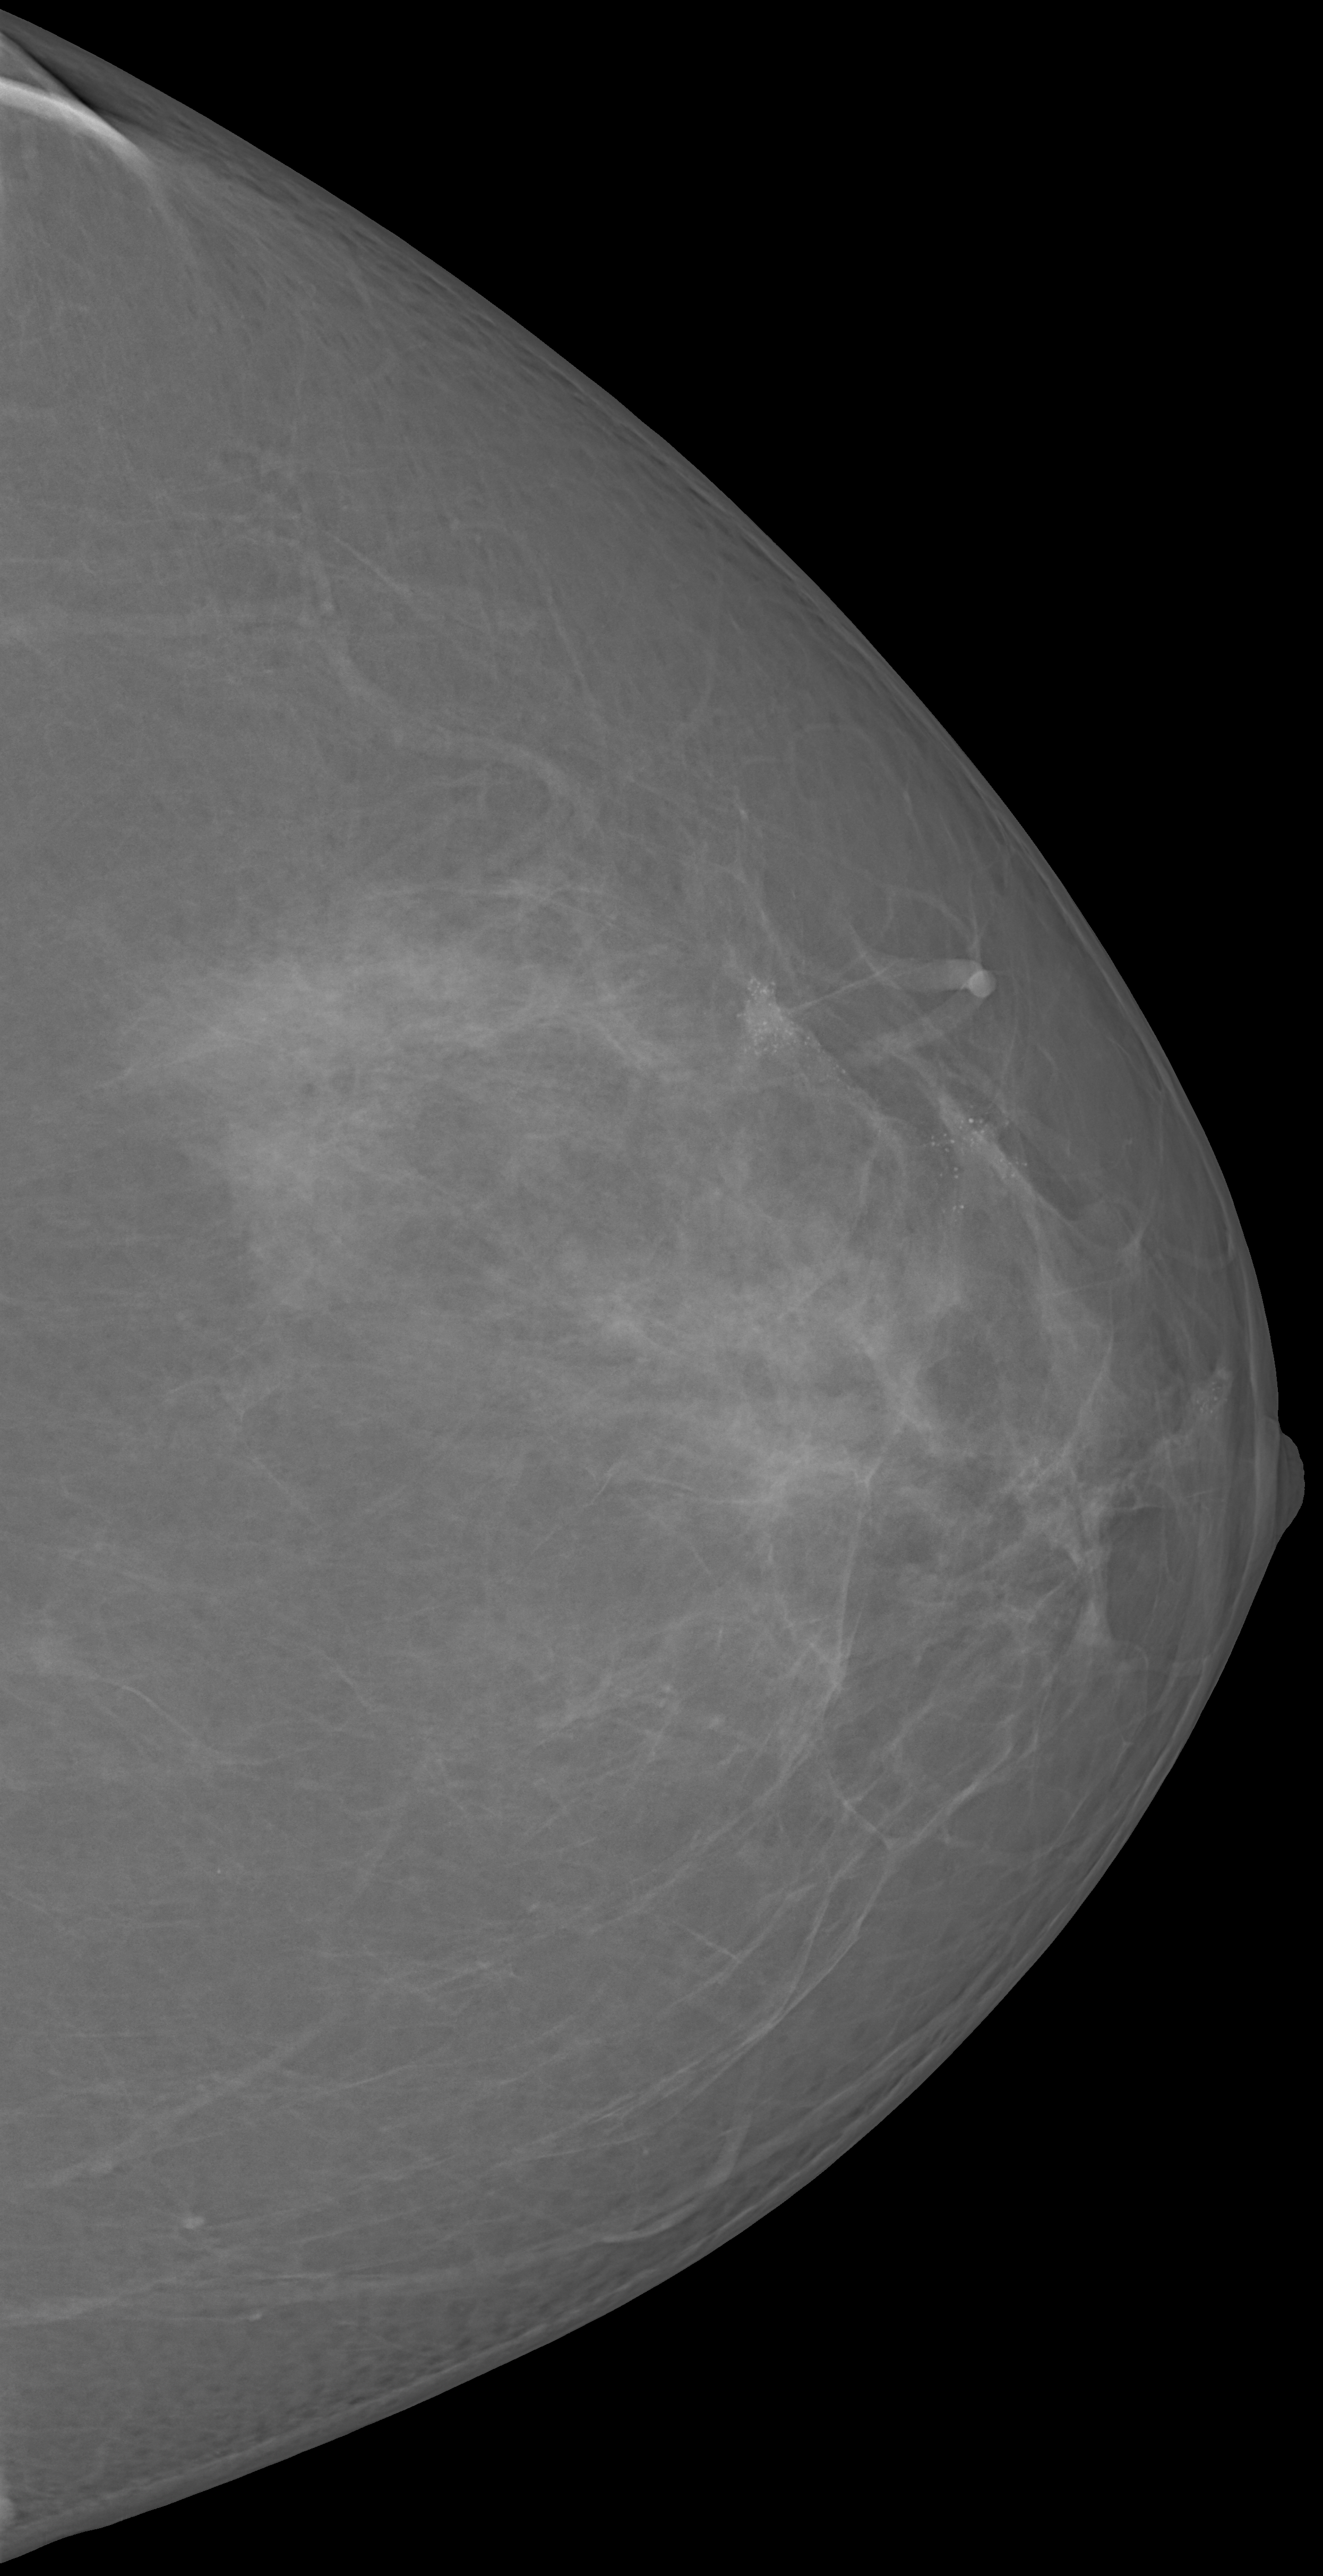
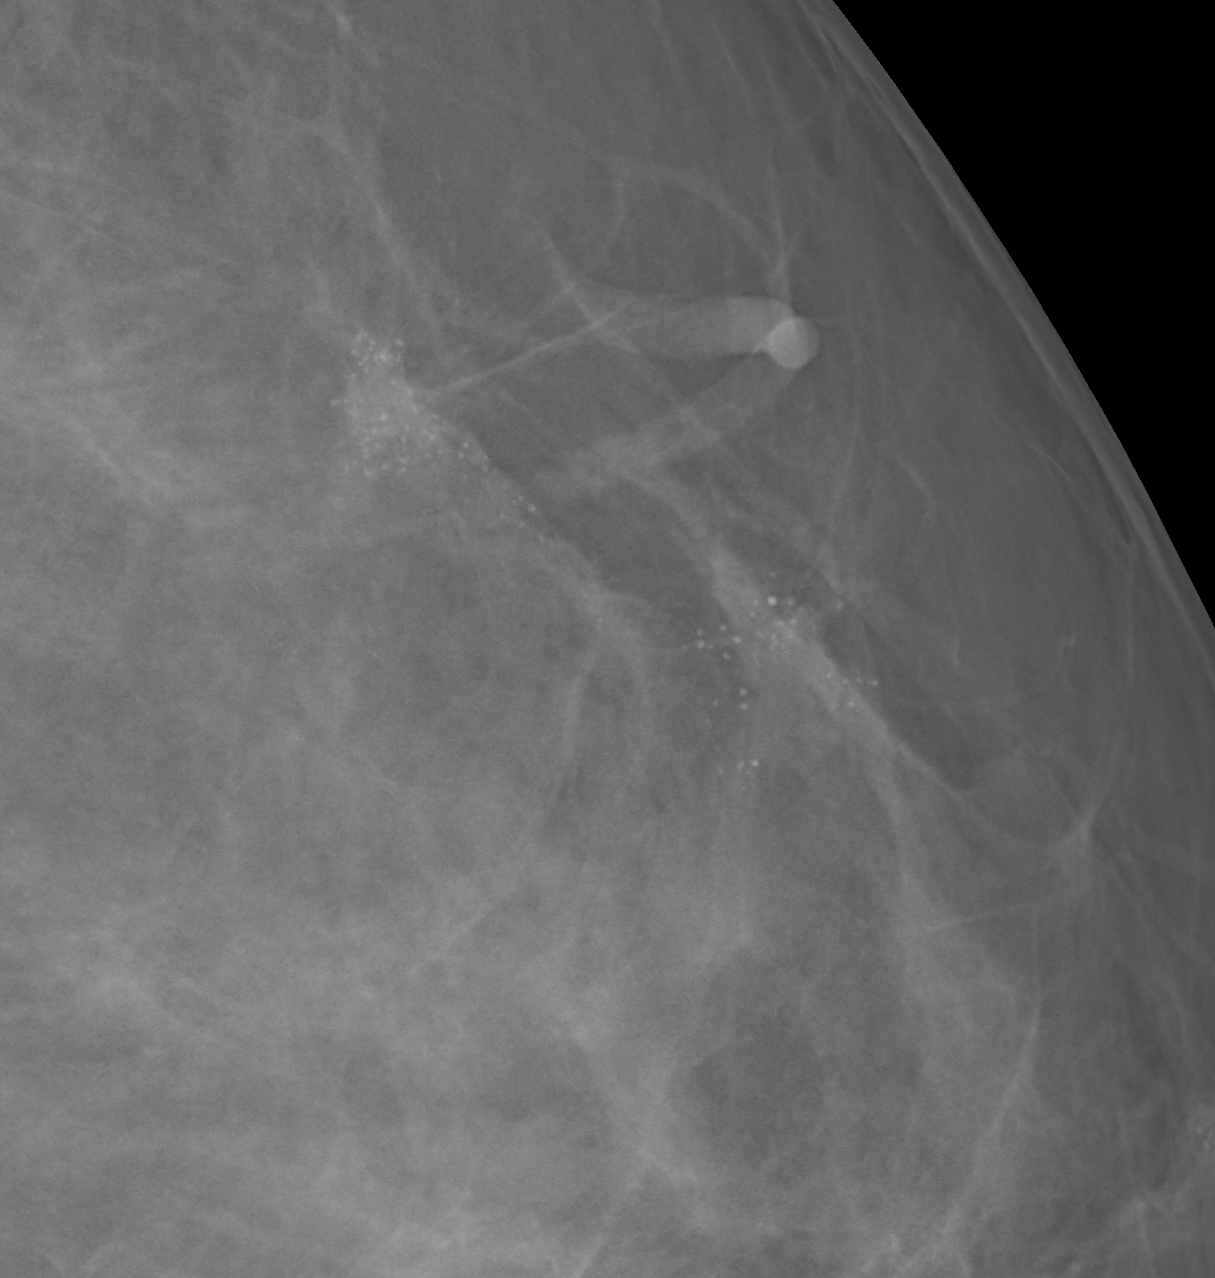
Left CC mammogram.
Acquired on a Philips unit.
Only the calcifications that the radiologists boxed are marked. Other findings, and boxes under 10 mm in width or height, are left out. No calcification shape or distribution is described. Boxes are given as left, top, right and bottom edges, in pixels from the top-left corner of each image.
{"image": 1, "finding": "microcalcifications", "boxes": [{"left": 720, "top": 968, "right": 1036, "bottom": 1231}]}
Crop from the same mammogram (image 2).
{"image": 2, "finding": "microcalcifications", "boxes": [{"left": 299, "top": 313, "right": 894, "bottom": 808}]}